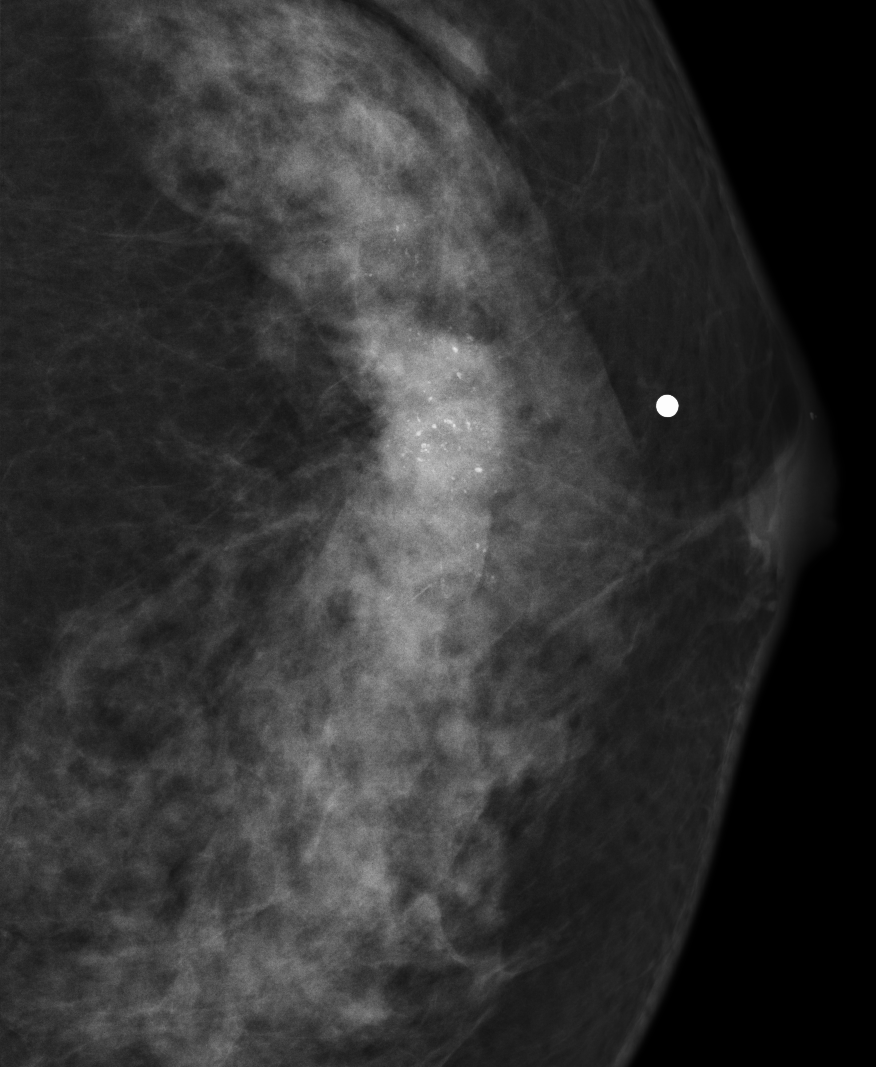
Close-up crop from a mammogram.
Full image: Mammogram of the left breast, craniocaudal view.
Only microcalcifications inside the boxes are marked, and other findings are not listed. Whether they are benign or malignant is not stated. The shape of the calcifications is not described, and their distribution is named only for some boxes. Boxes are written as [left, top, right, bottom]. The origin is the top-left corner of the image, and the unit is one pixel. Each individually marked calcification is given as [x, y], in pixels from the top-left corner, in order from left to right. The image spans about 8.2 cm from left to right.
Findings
Microcalcifications are marked (one box): [336, 176, 521, 606].
Size of the box: about 17 x 40 mm (width x height).
Individual microcalcifications marked (36): [370, 274], [394, 240], [397, 228], [403, 454], [404, 467], [406, 253], [408, 420], [409, 340], [410, 329], [414, 220], [416, 256], [418, 333], [418, 433], [419, 420], [419, 459], [424, 445], [428, 382], [430, 398], [434, 426], [442, 445], [449, 421], [451, 498], [452, 478], [452, 490], [455, 349], [458, 374], [459, 447], [465, 491], [468, 423], [477, 545], [478, 469], [484, 550], [488, 442], [489, 448], [492, 577], [495, 491].